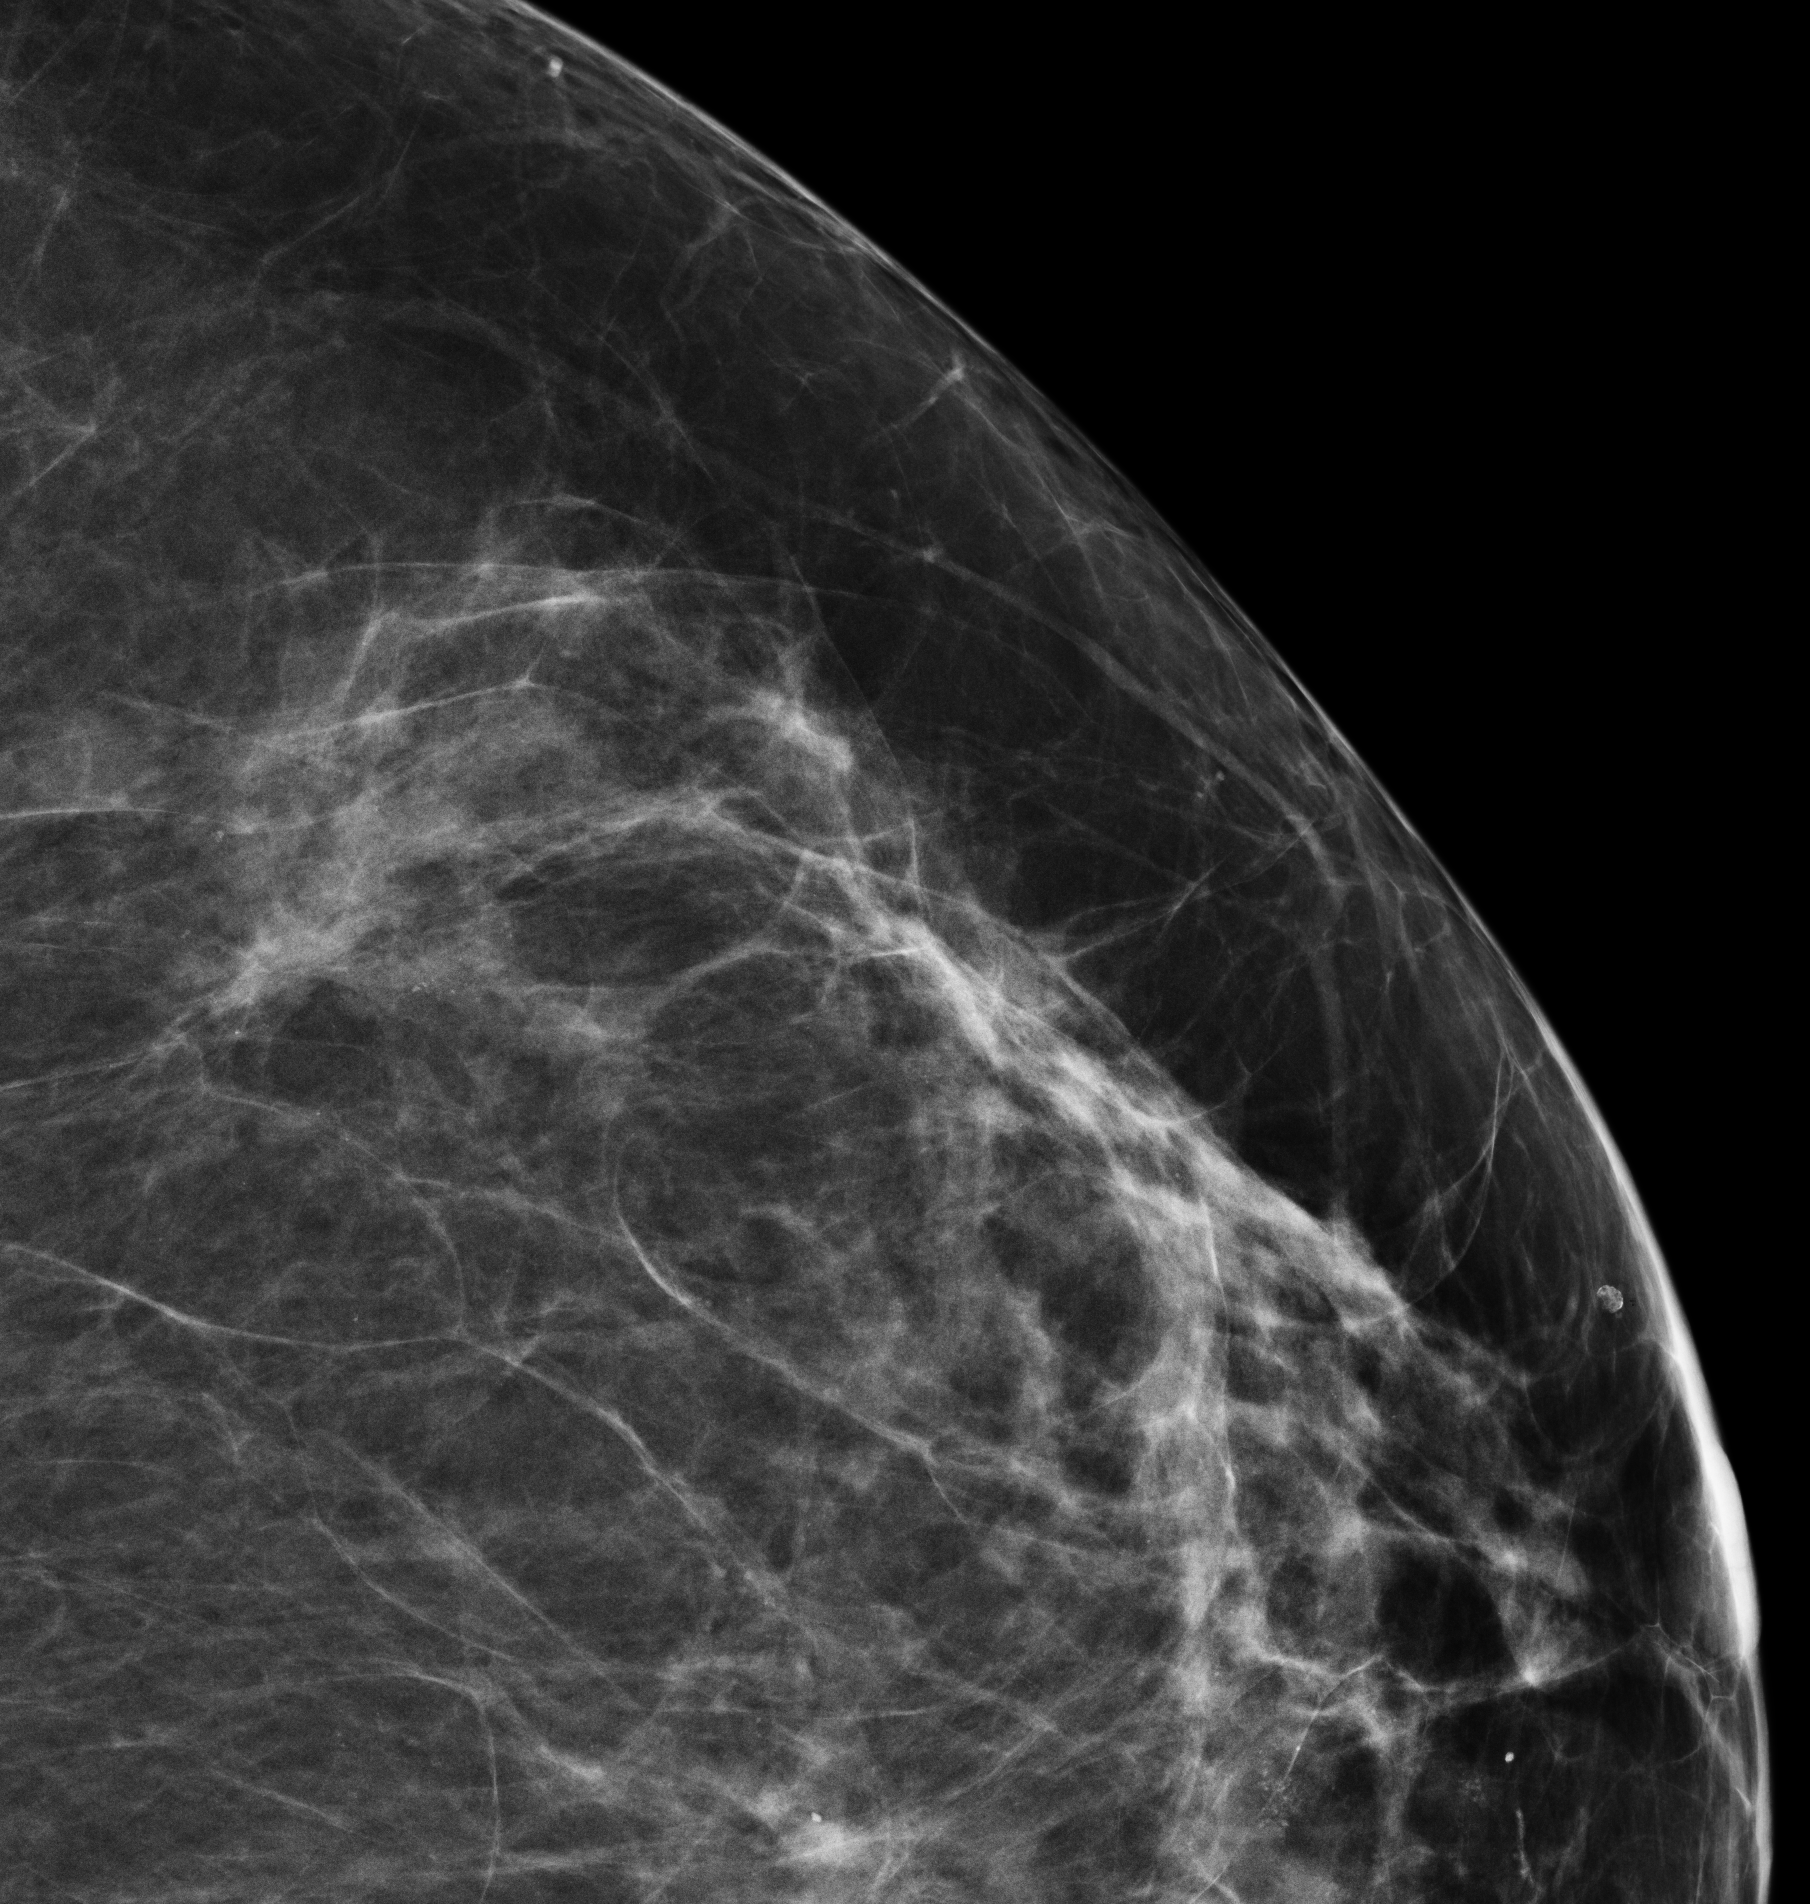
Part of a mammogram, cropped from the full view.
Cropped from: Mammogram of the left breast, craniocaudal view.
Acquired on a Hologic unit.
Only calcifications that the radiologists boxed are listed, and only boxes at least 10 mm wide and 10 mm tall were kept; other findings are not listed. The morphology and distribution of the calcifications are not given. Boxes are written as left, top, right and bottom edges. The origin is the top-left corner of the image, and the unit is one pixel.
Marked calcifications: (left=190, top=583, right=721, bottom=1114)